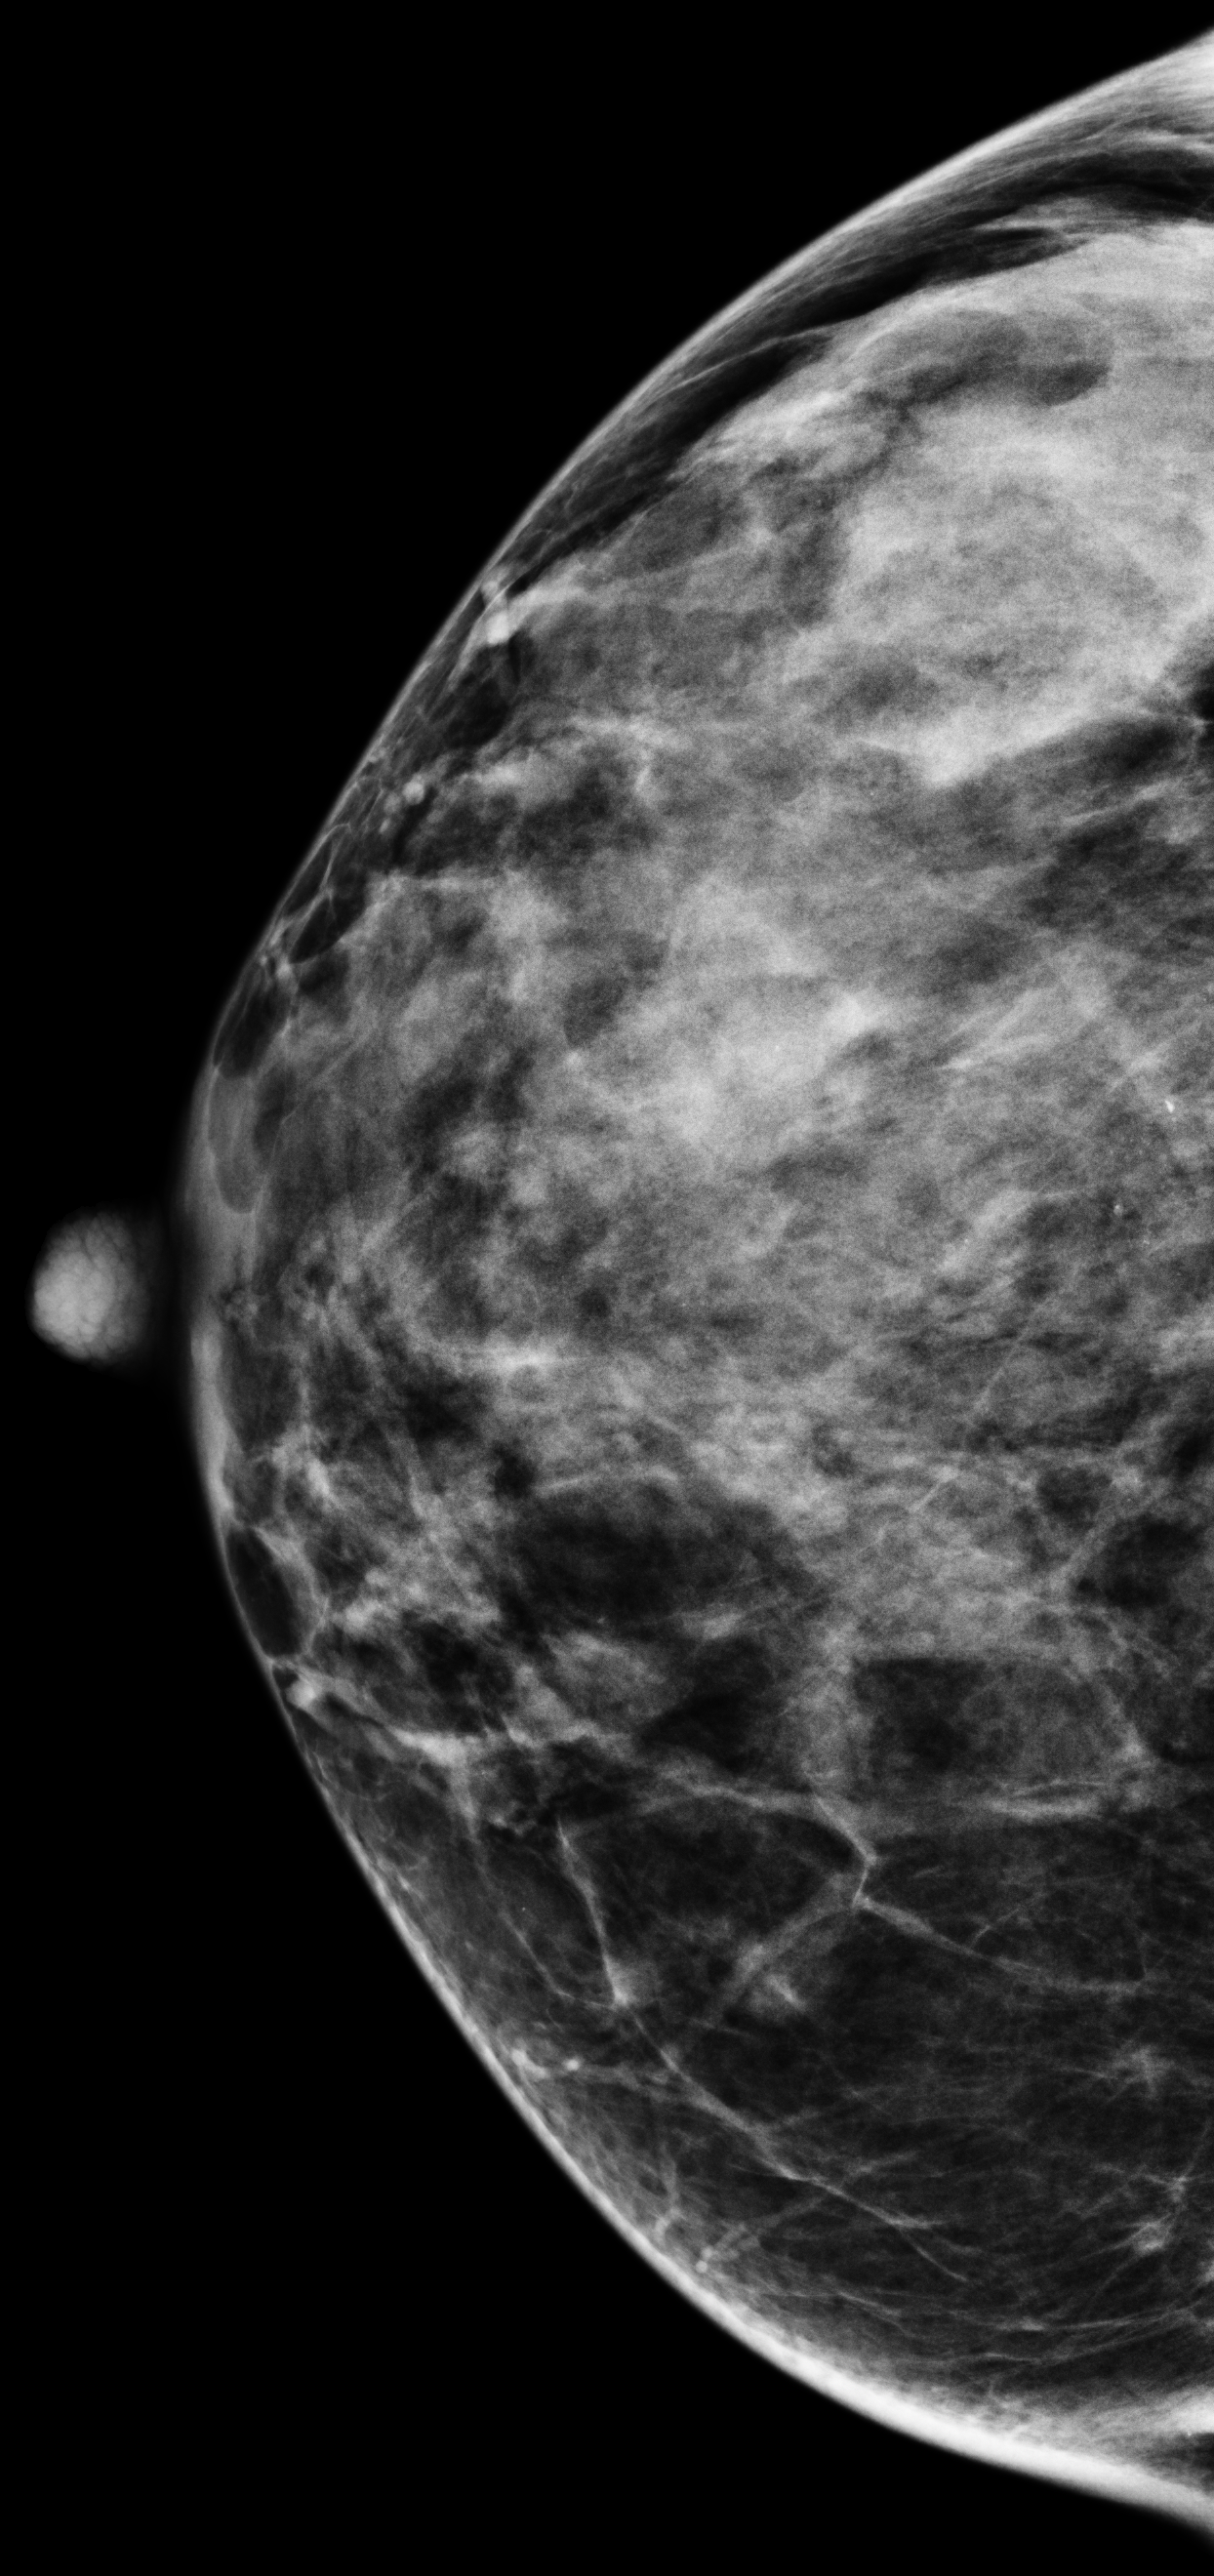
Examination: mammography. Right breast, craniocaudal view.
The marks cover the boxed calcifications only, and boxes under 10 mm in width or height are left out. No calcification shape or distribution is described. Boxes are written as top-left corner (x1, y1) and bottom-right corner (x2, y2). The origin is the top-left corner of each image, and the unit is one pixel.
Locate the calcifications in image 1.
The radiologists marked microcalcifications in image 1: (x1=913, y1=1057, x2=1214, y2=1367).
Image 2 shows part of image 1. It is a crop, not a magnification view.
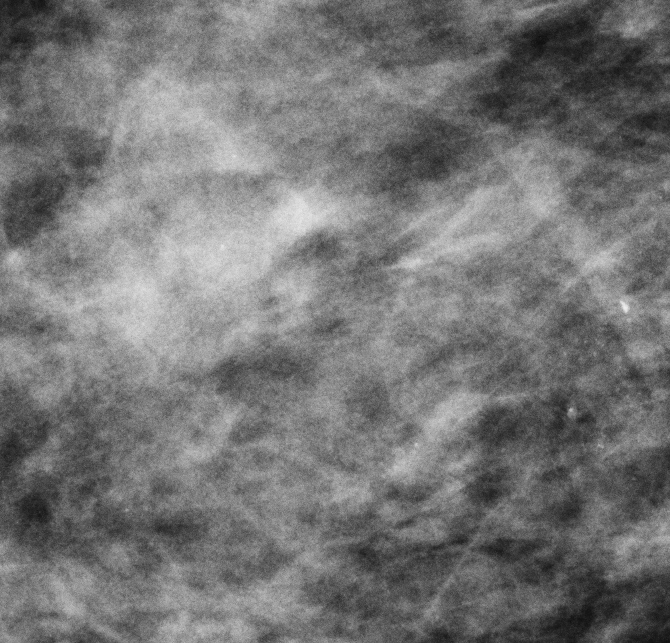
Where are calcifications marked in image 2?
Microcalcifications are marked in image 2 (one box): (x1=362, y1=256, x2=670, y2=574).